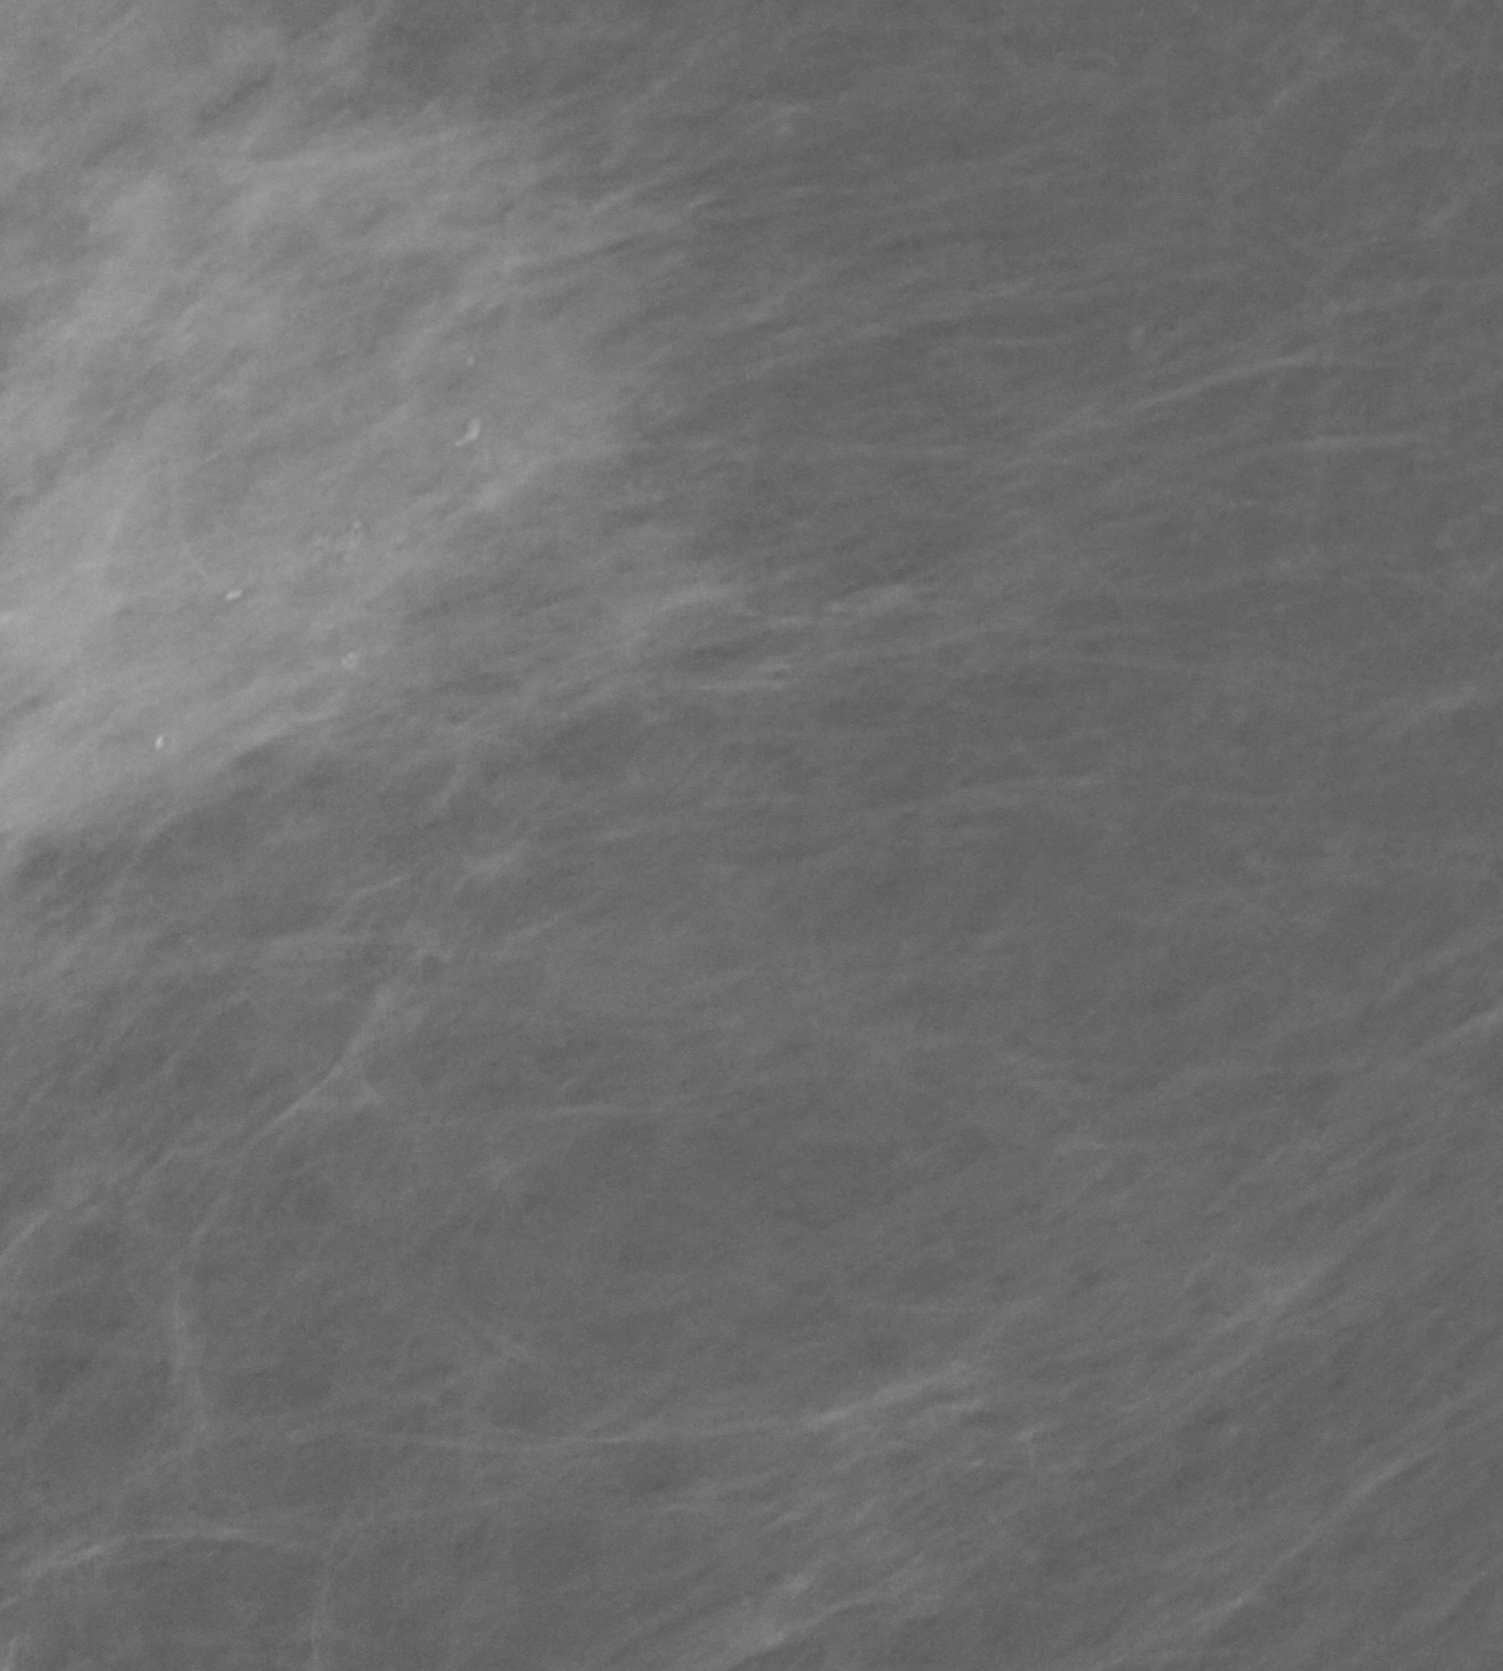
This image is cropped from a mammogram.
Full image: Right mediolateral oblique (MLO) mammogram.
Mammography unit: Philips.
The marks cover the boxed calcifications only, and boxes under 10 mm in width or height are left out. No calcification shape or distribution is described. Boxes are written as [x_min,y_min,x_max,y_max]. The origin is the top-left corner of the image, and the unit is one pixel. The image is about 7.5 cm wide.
In the image, one box marks microcalcifications, at [147,359,503,784].
The box measures about 18 x 21 mm (width x height).